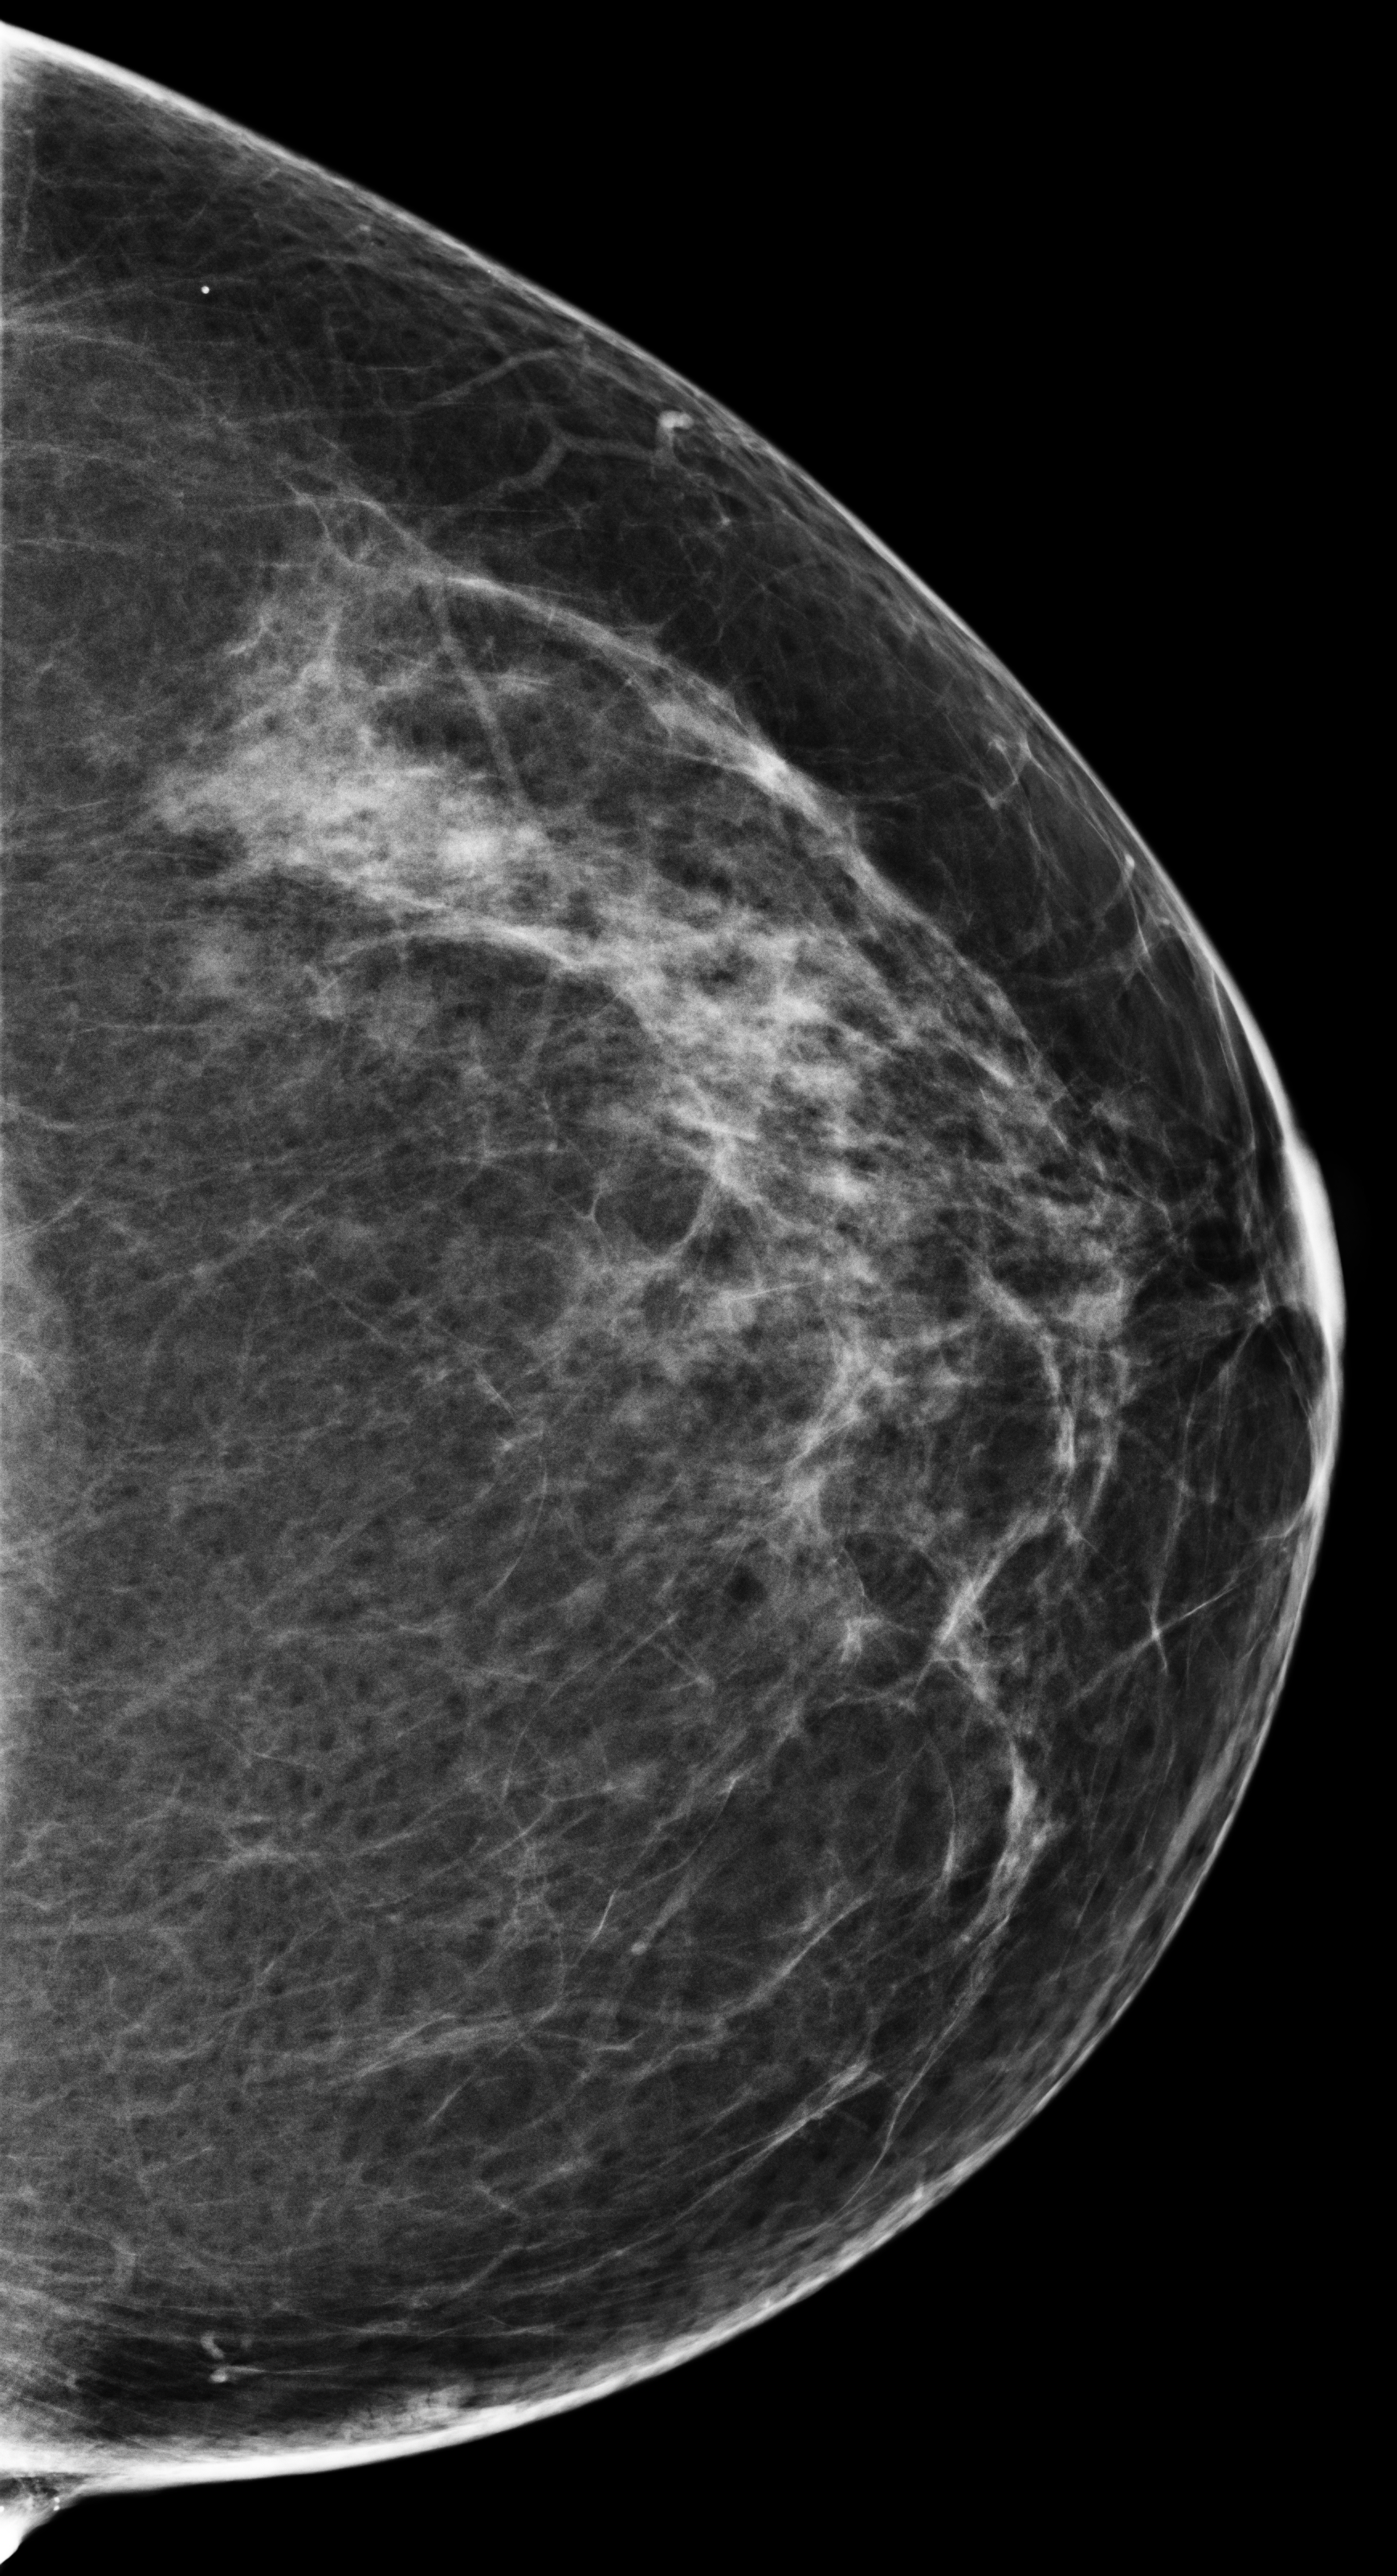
Examination: mammography. Left breast, CC view.
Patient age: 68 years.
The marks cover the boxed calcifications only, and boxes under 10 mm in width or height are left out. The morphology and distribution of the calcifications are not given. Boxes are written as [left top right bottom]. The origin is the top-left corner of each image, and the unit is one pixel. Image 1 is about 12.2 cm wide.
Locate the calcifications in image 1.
The radiologists marked calcifications in image 1: [515 874 704 1013].
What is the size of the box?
The box measures about 17 x 12 mm (width x height).
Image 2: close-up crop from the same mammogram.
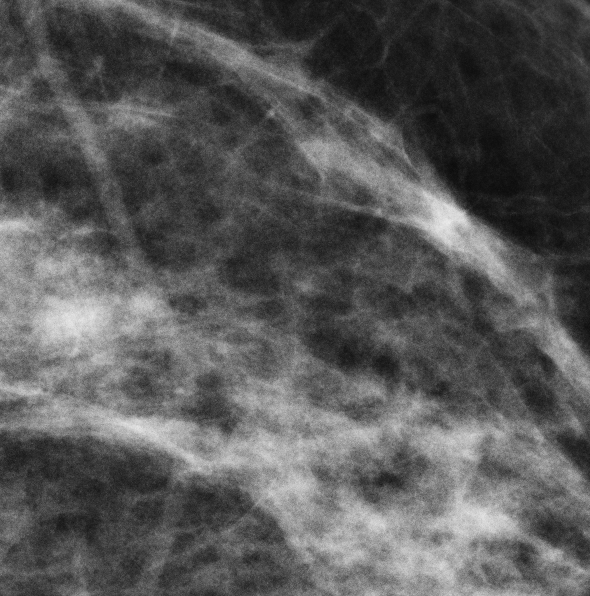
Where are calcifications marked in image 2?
In image 2, the box around the marked calcifications lies at [129 352 365 525].